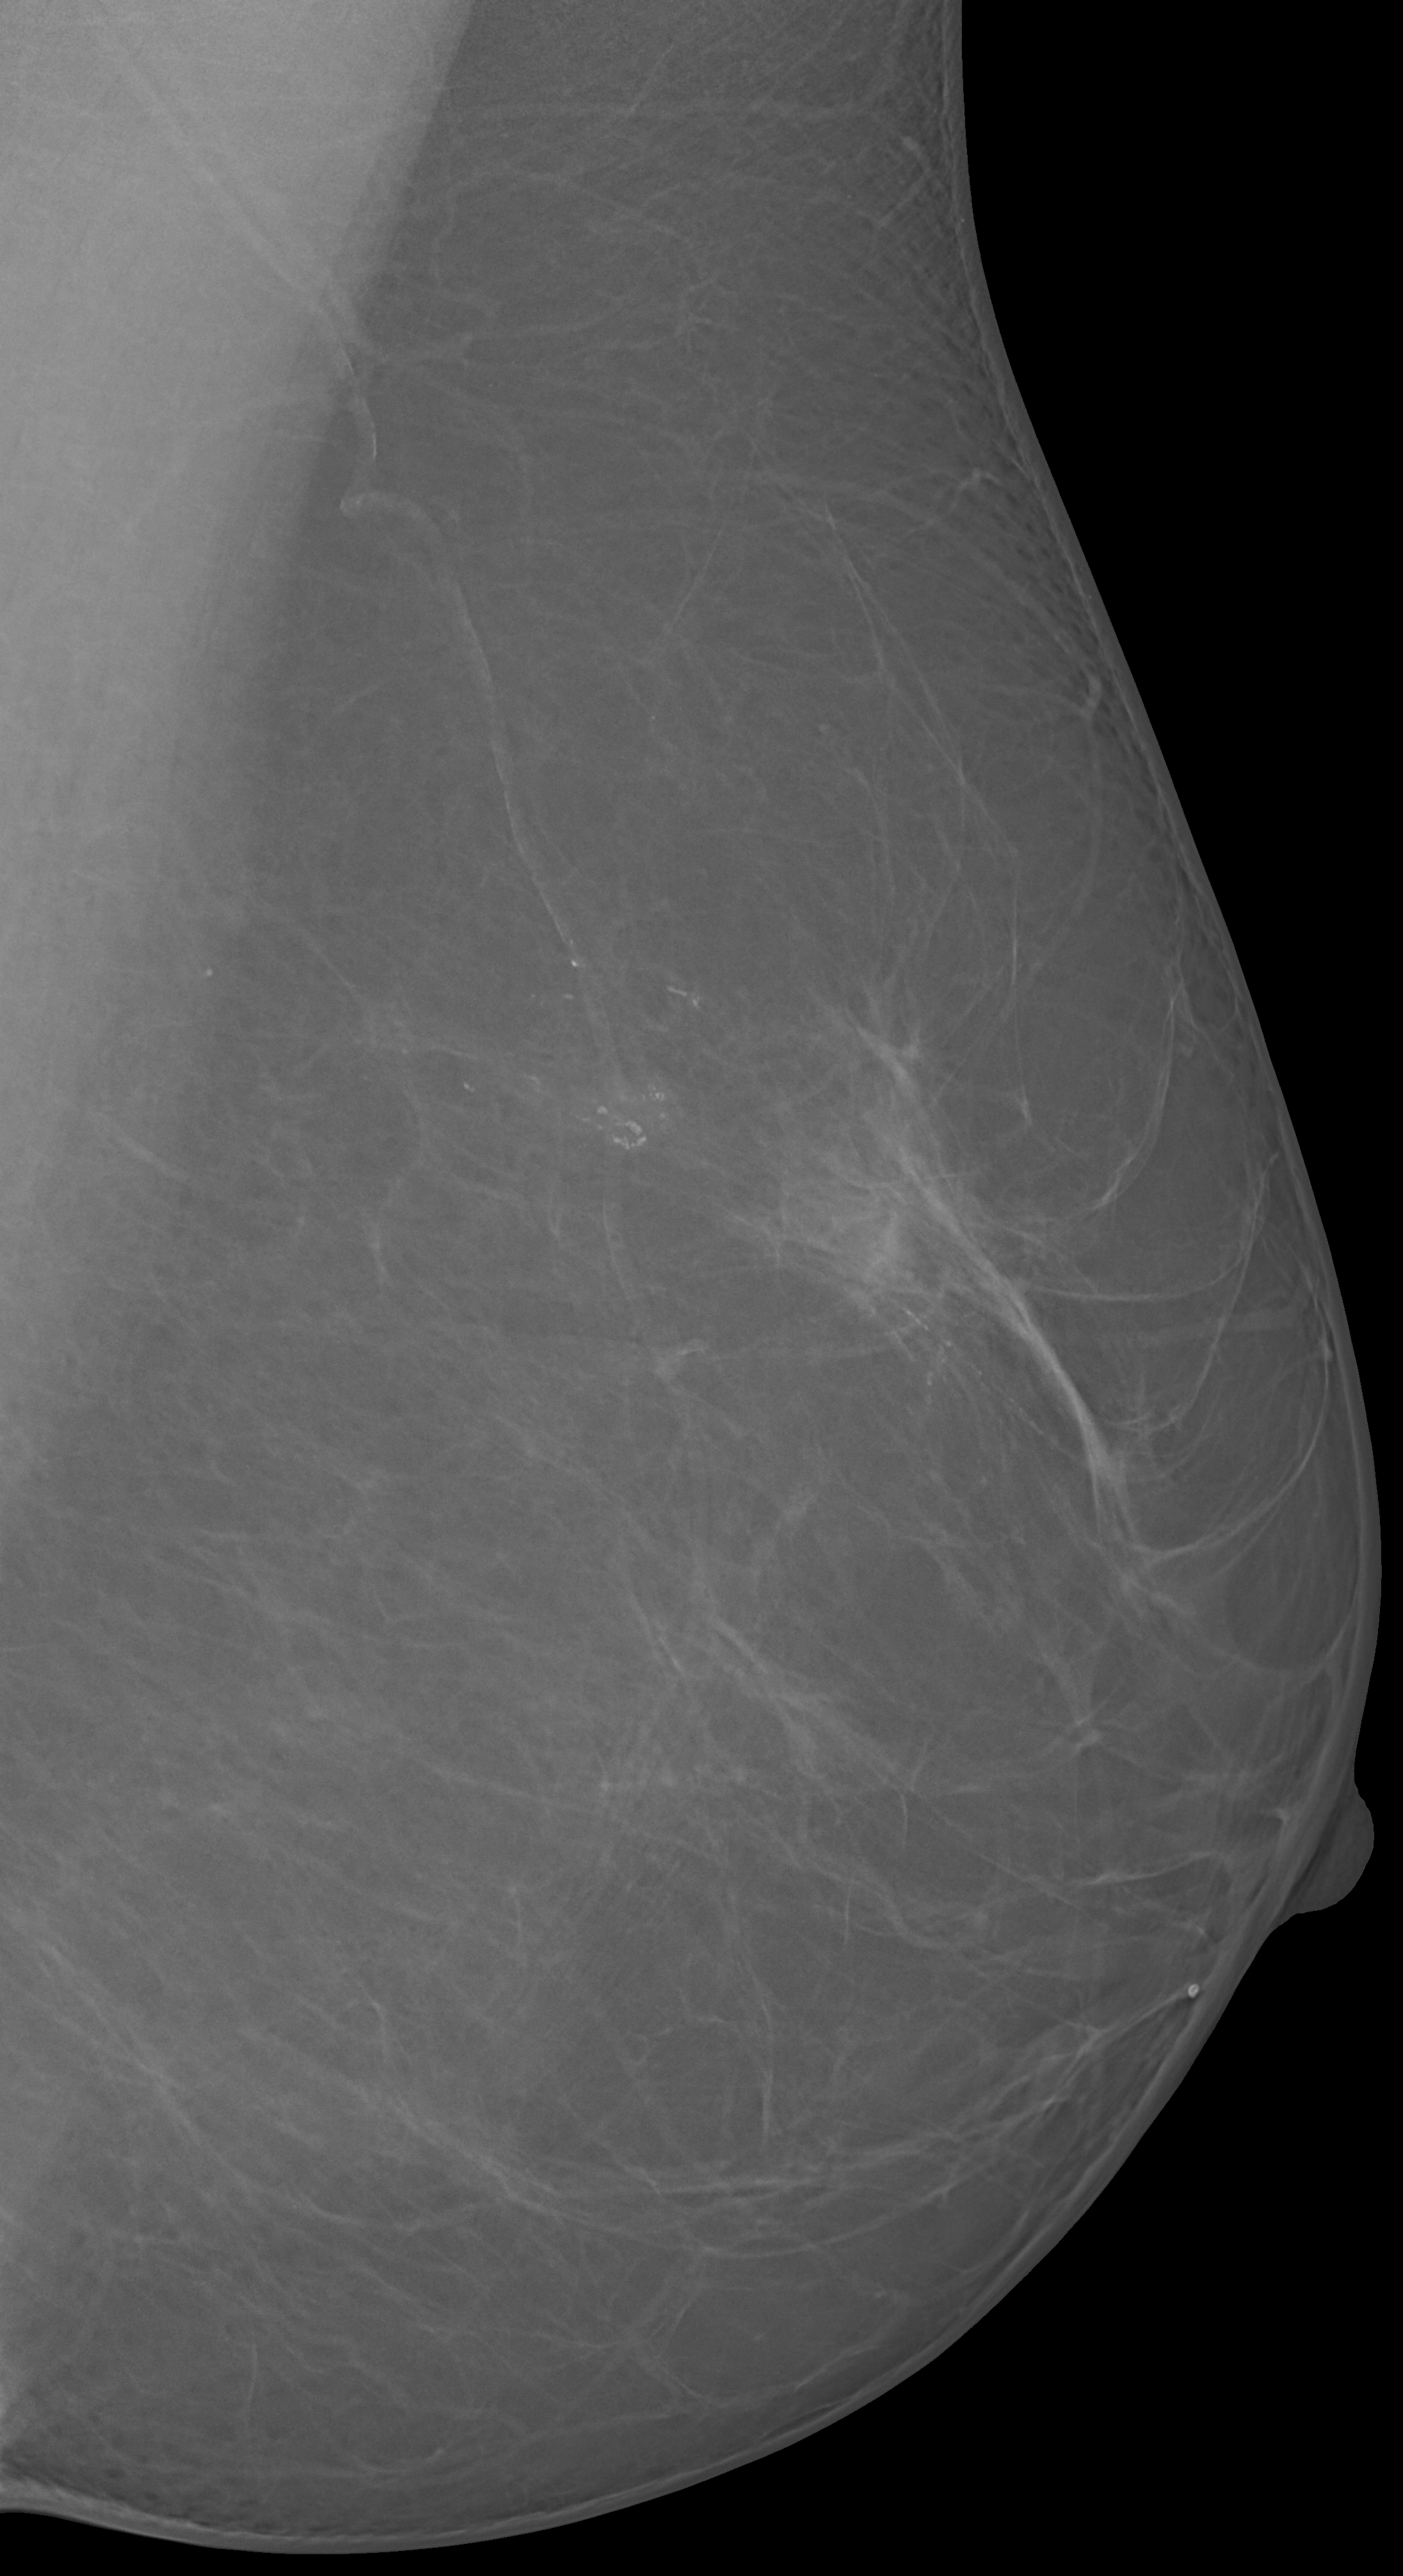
Mammogram of the left breast, MLO view.
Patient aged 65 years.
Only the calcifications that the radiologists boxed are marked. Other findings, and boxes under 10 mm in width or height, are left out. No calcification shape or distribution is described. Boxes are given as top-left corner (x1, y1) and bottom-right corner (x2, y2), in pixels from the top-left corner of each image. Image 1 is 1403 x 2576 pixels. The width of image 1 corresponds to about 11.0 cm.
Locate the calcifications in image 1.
Marked in image 1: calcifications, at (x1=372, y1=948, x2=1141, y2=1485).
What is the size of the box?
The box measures about 60 x 42 mm (width x height).
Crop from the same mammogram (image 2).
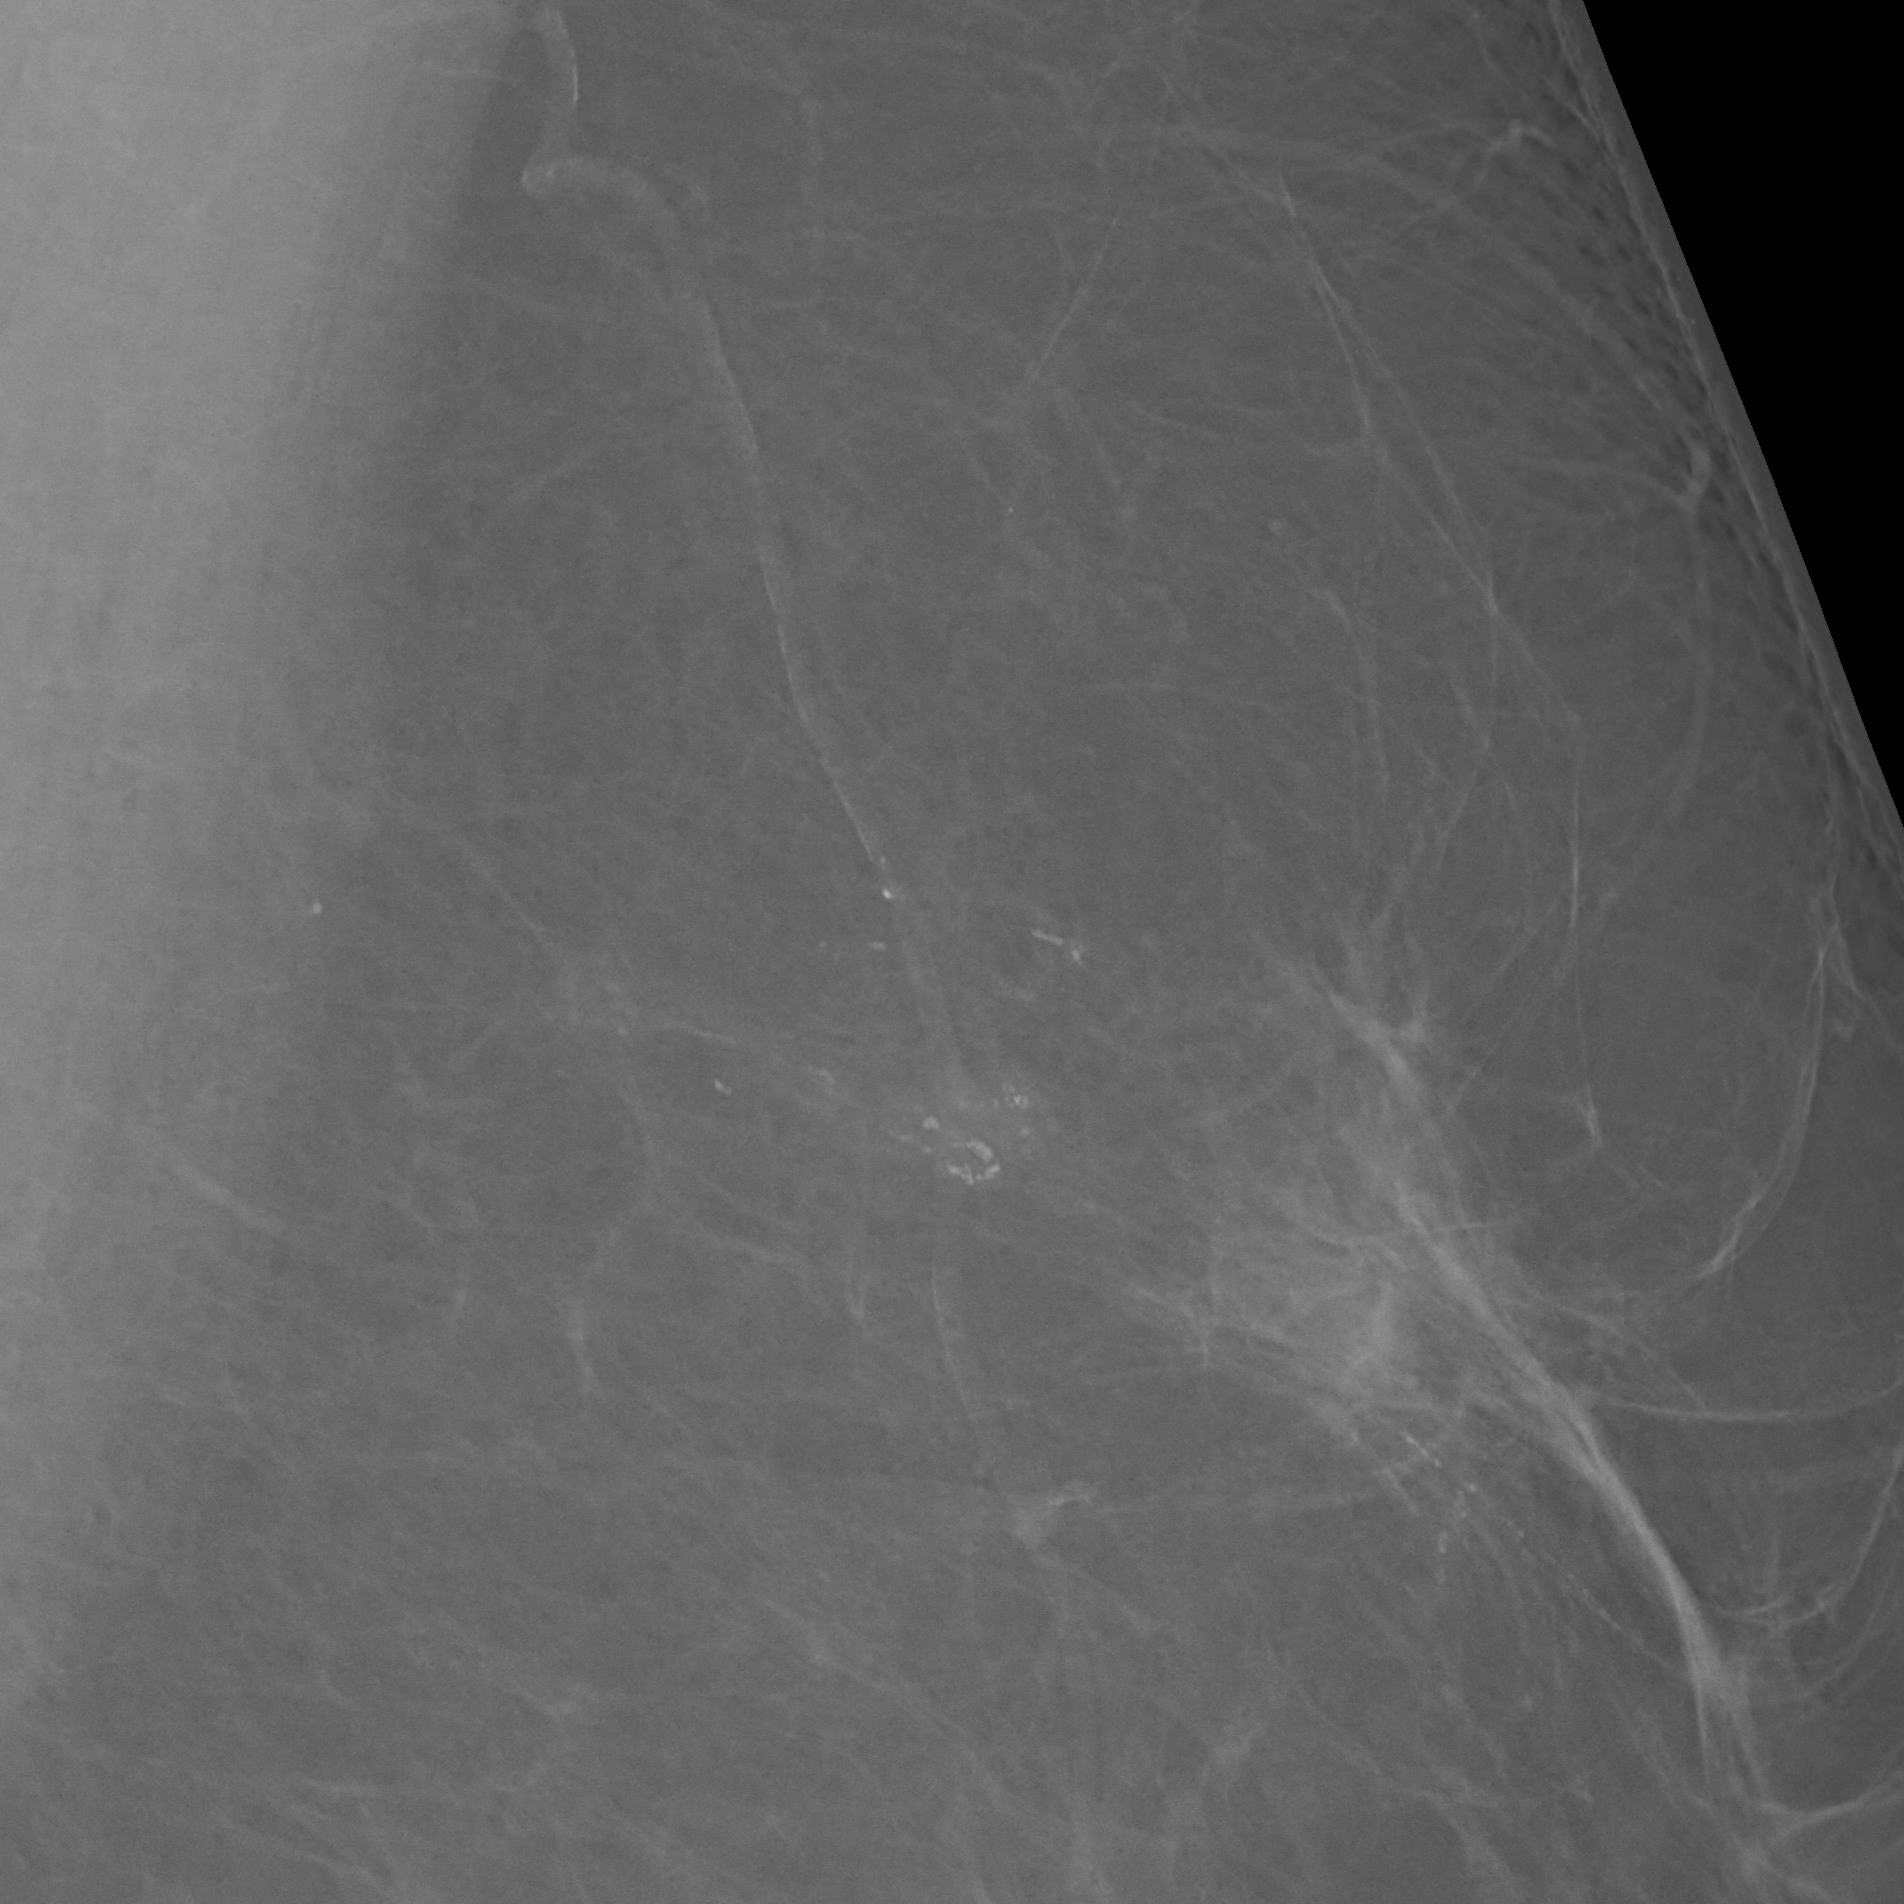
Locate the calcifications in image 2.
Calcifications are marked in image 2 (one box): (x1=571, y1=870, x2=1773, y2=1708).